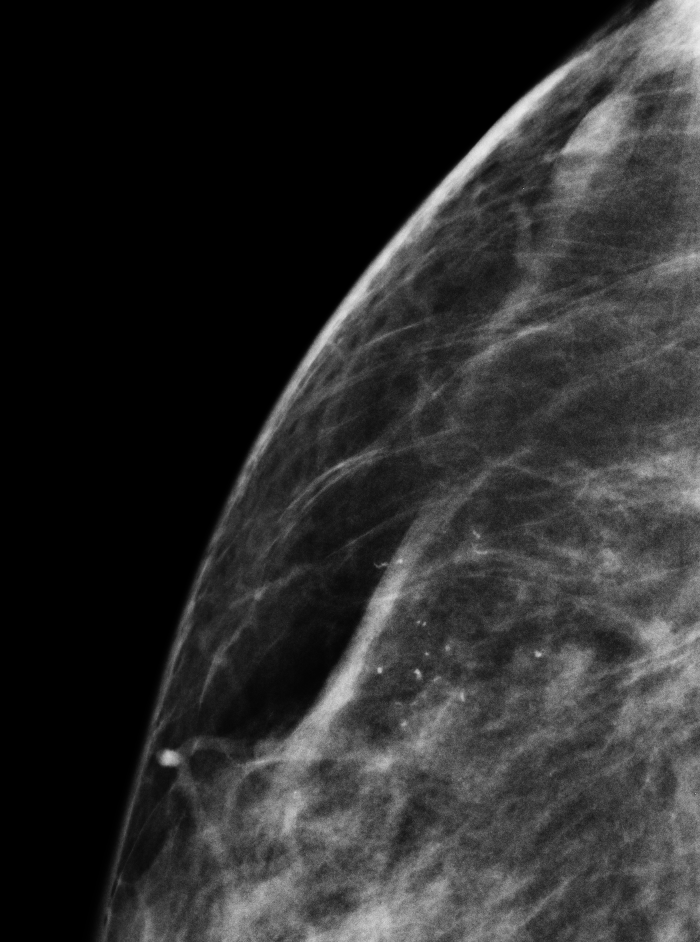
Cropped detail of a digital mammogram.
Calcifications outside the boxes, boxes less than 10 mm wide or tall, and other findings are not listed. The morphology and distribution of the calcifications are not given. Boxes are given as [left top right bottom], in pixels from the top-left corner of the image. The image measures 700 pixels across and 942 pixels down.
Microcalcifications are marked (one box): [356 524 556 737].